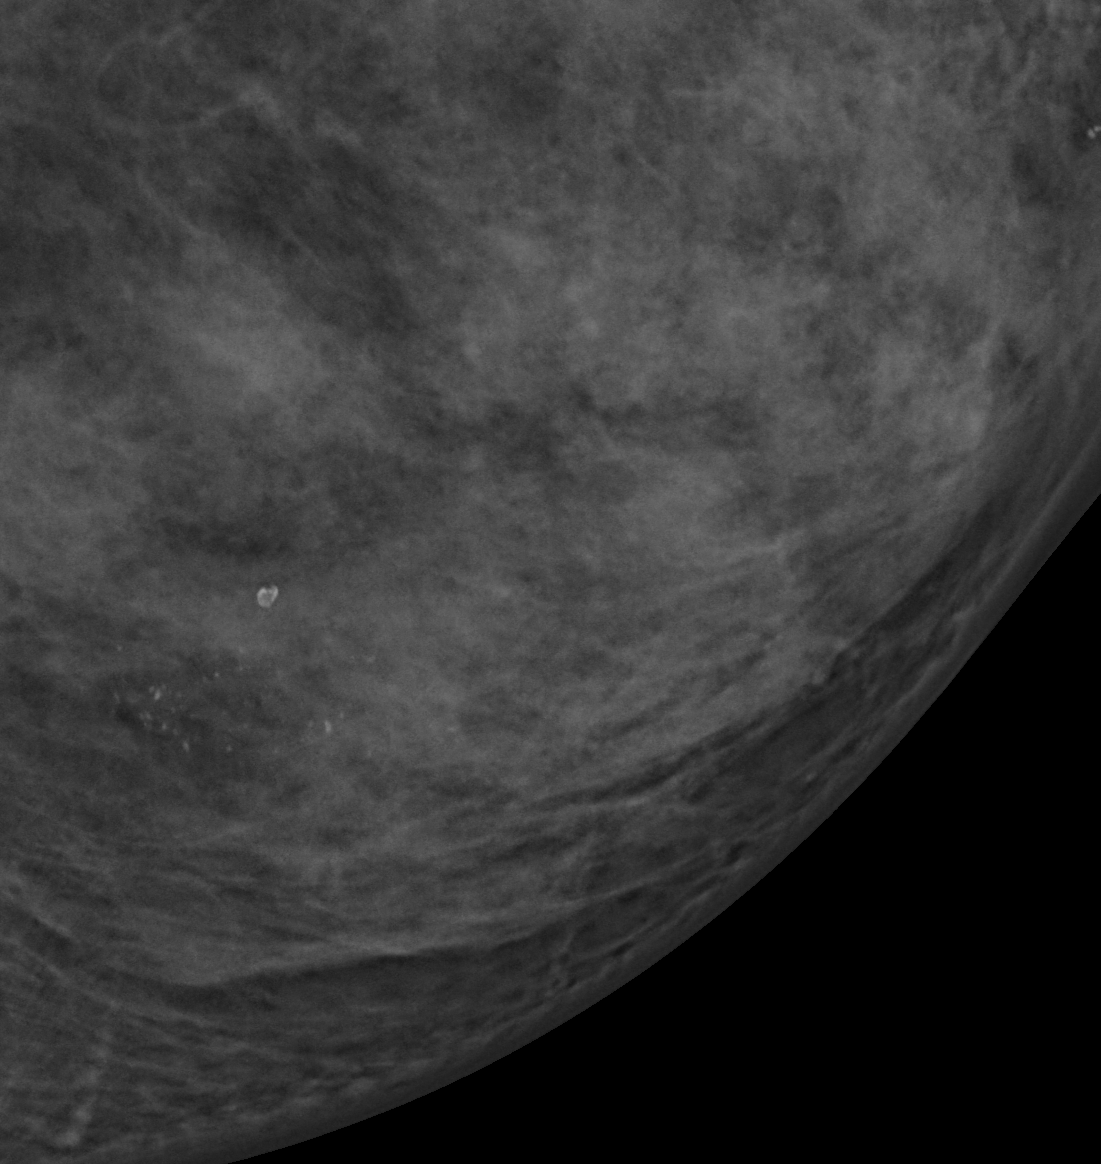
This image is cropped from a mammogram.
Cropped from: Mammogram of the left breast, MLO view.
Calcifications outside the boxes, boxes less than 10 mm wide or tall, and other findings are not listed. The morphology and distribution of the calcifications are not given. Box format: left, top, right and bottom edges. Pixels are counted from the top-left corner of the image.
Marked: calcifications, at (left=109, top=599, right=399, bottom=800).